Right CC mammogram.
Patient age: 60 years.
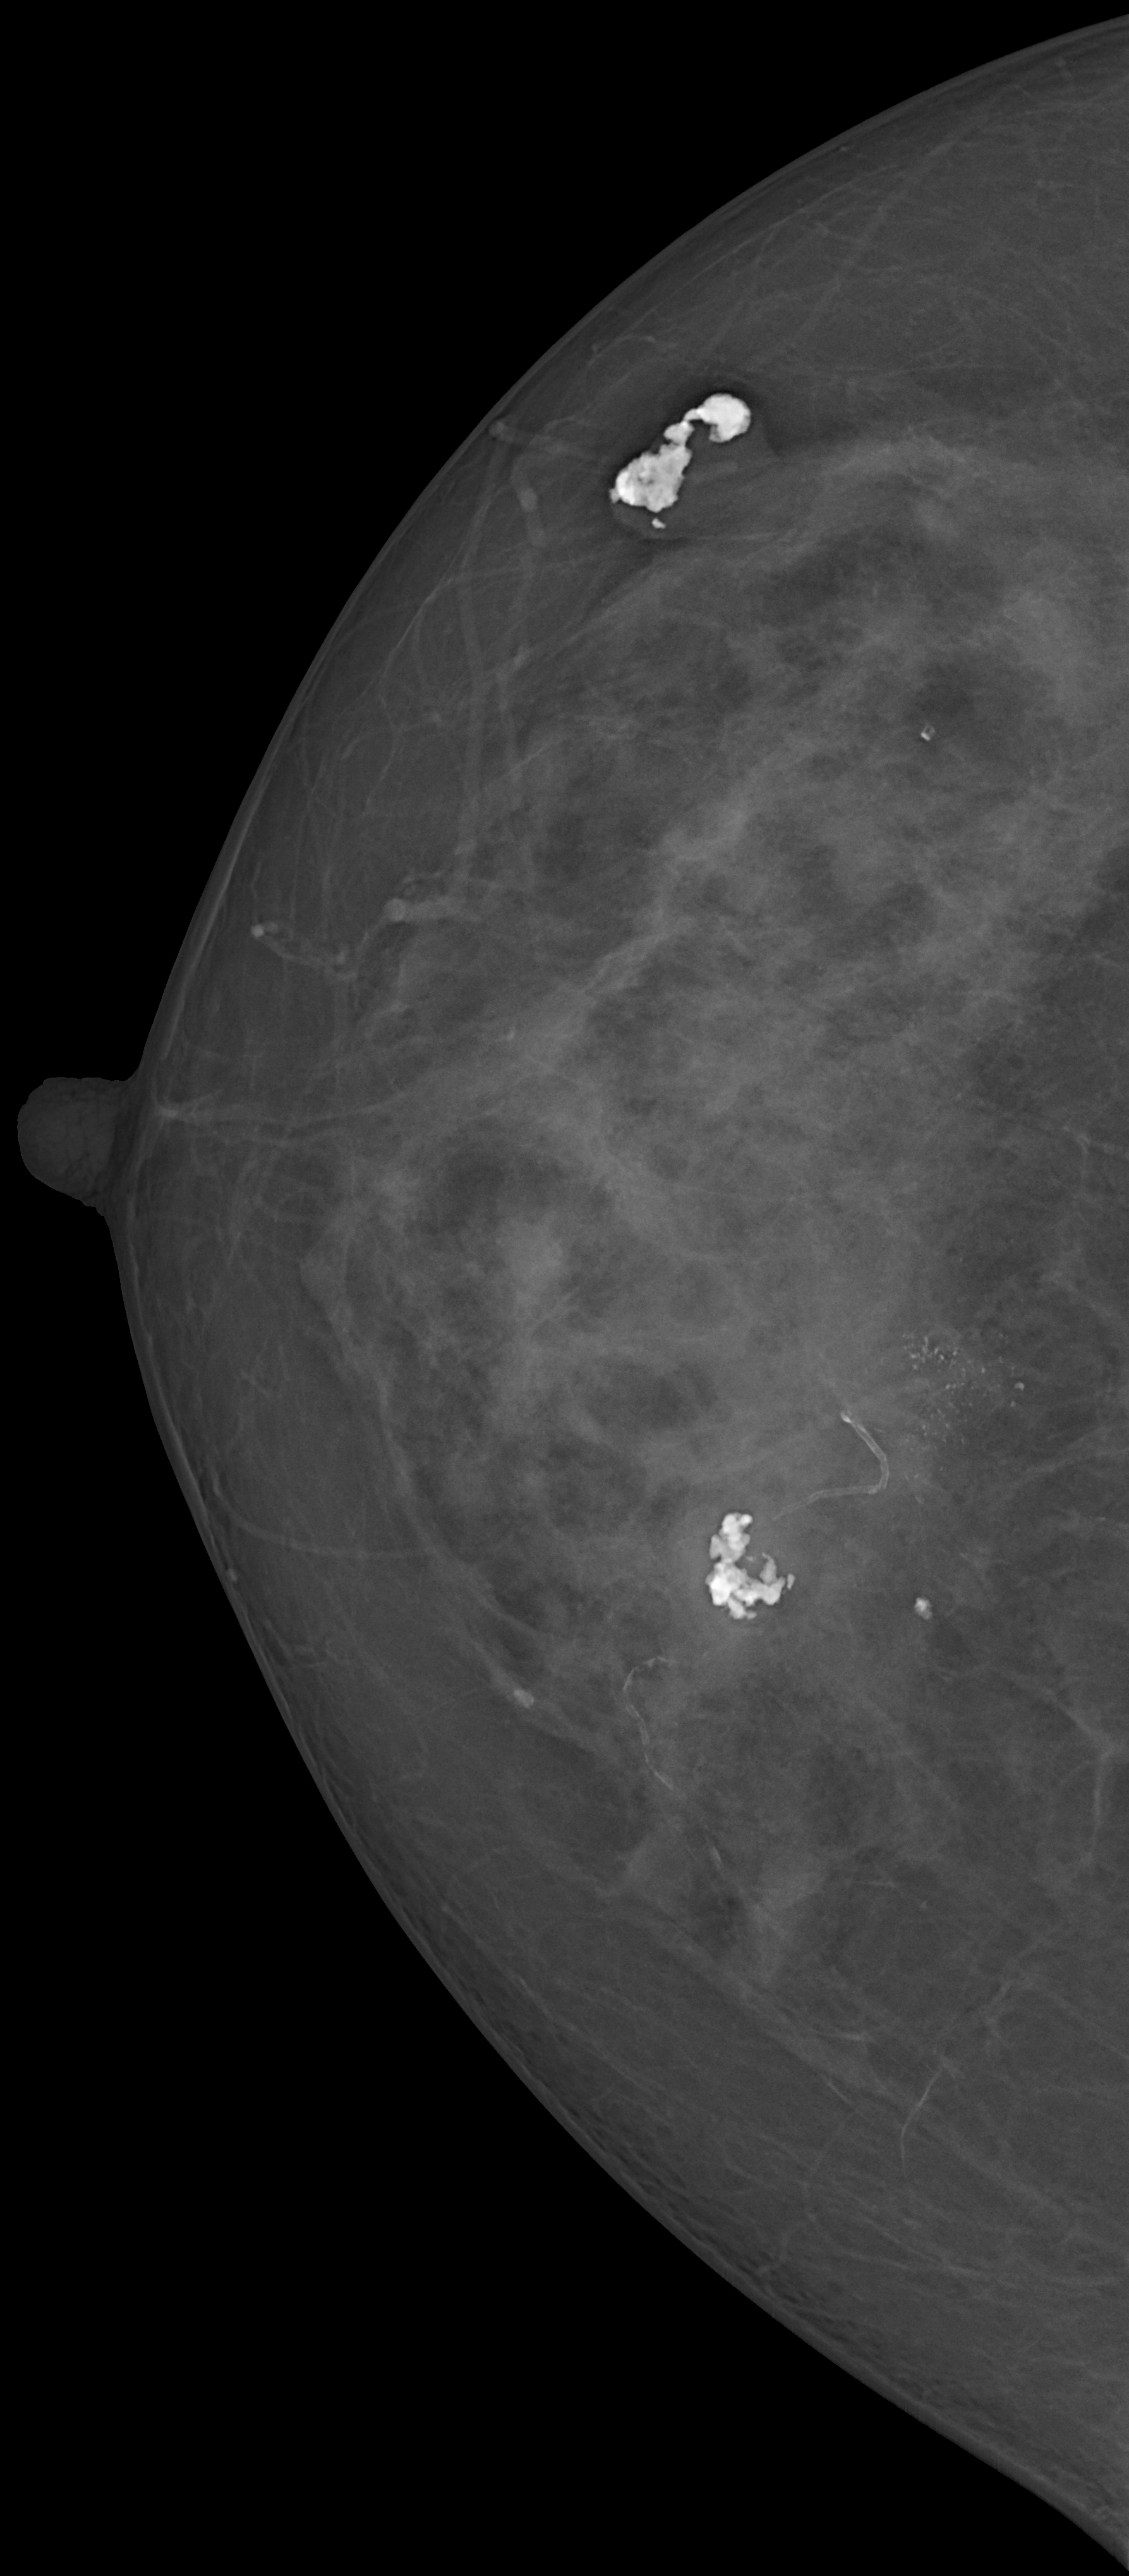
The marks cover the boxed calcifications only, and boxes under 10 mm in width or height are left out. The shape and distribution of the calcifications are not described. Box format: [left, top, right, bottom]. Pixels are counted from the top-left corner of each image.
{"image": 1, "finding": "calcifications", "boxes": [[868, 1319, 1039, 1519]]}
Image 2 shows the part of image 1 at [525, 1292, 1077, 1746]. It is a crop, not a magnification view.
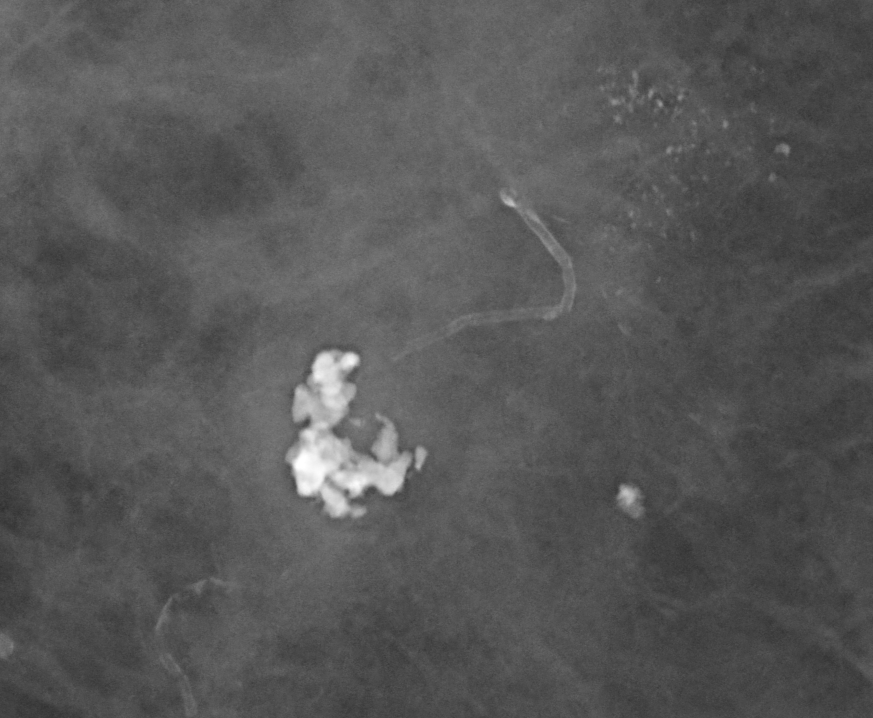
{"image": 2, "finding": "calcifications", "boxes": [[543, 43, 814, 360]]}